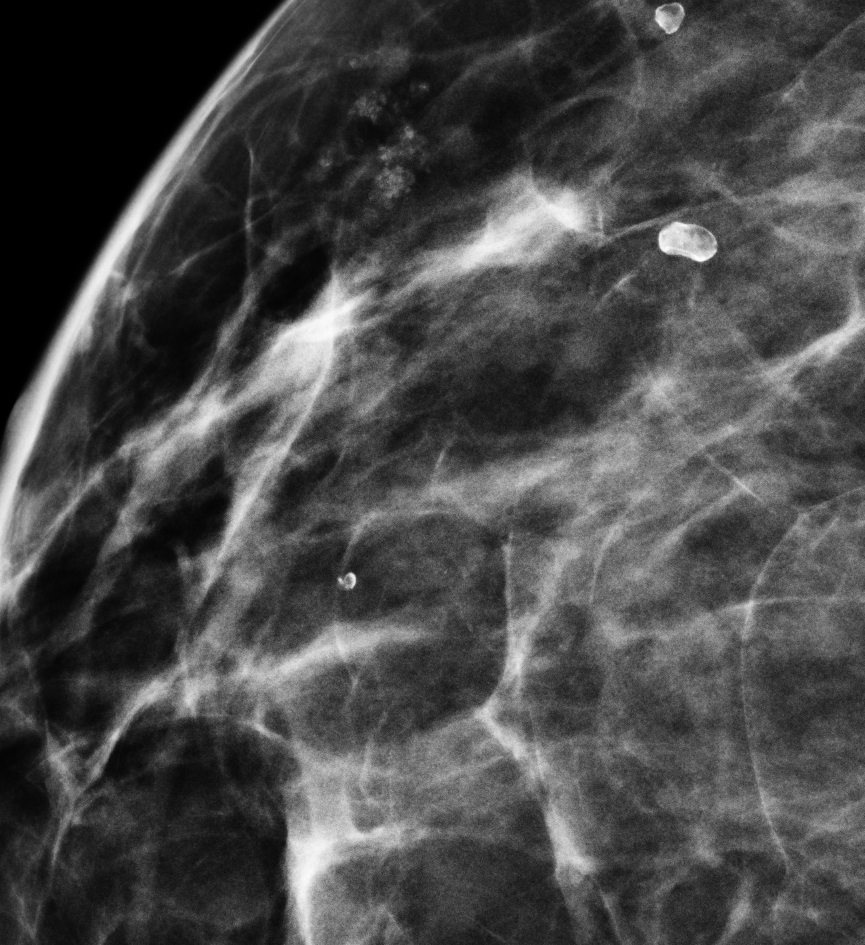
Part of a mammogram, cropped from the full view.
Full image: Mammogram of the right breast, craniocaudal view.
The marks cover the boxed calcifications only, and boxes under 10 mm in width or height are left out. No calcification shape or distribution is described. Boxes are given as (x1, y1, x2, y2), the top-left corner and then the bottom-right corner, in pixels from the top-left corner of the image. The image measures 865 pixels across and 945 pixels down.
Marked: calcifications, at (302, 45, 447, 223).